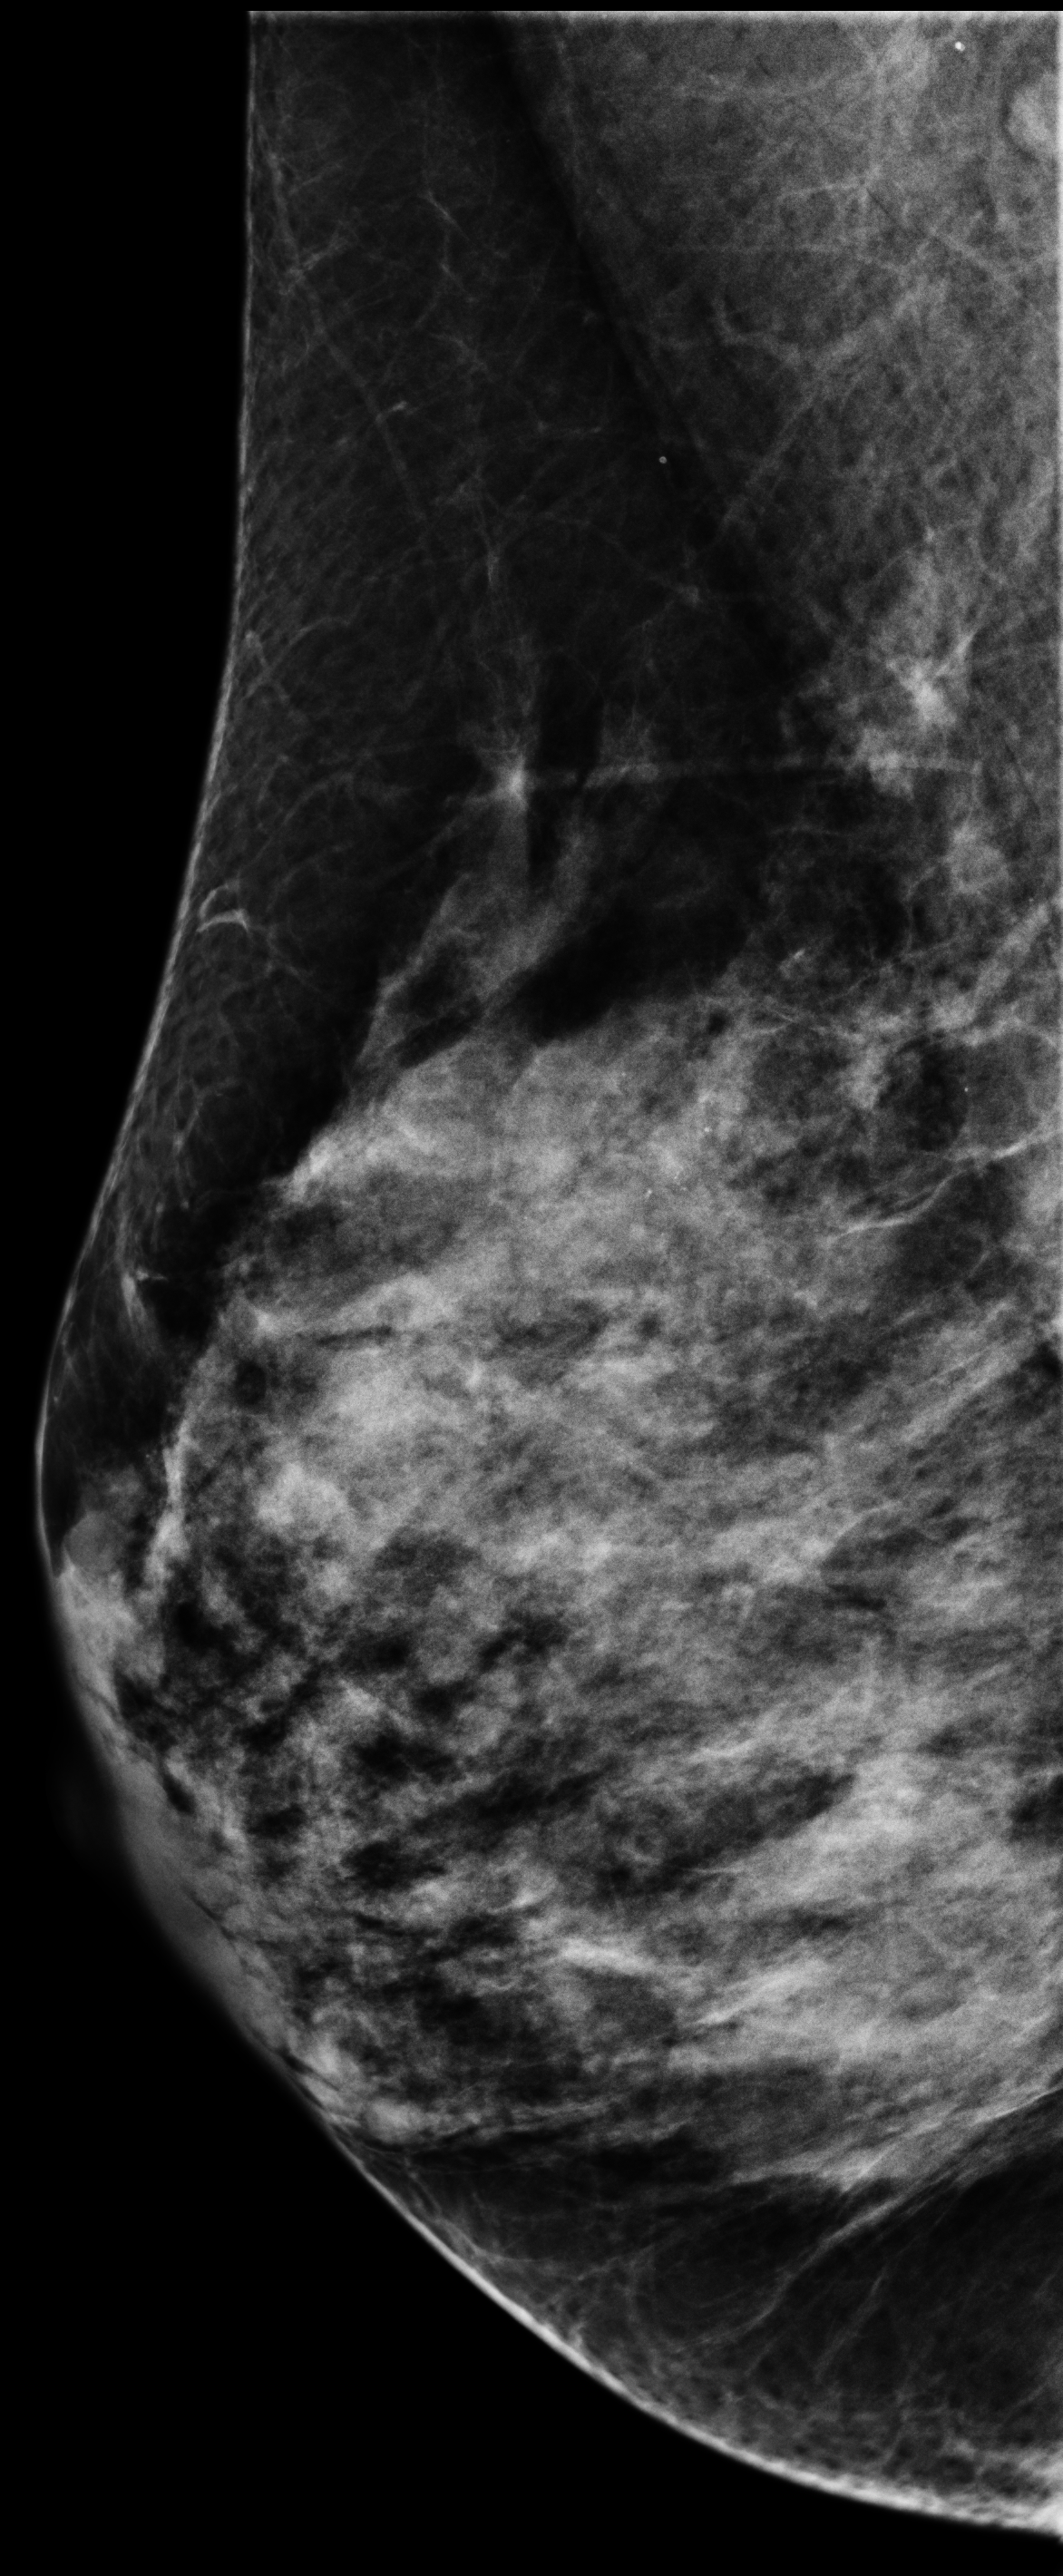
MLO view, right breast, digital mammogram.
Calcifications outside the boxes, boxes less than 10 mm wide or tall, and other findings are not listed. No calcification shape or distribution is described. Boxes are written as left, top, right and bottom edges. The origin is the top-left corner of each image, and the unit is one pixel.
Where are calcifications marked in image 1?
Microcalcifications are marked in image 1 (one box): {"left": 556, "top": 1050, "right": 826, "bottom": 1264}.
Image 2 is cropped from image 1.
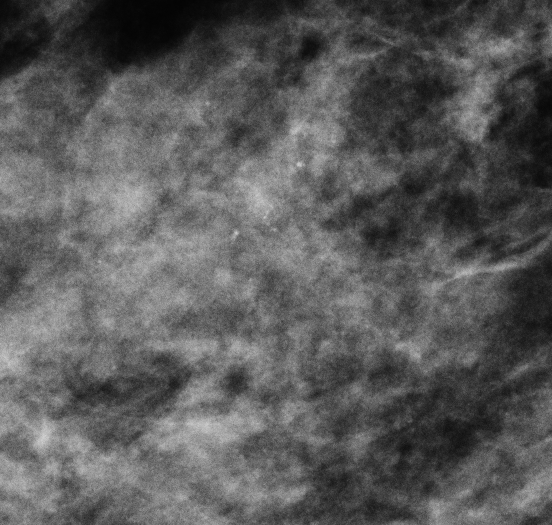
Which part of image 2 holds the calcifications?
The marked calcifications lie within {"left": 133, "top": 77, "right": 431, "bottom": 312} in image 2.